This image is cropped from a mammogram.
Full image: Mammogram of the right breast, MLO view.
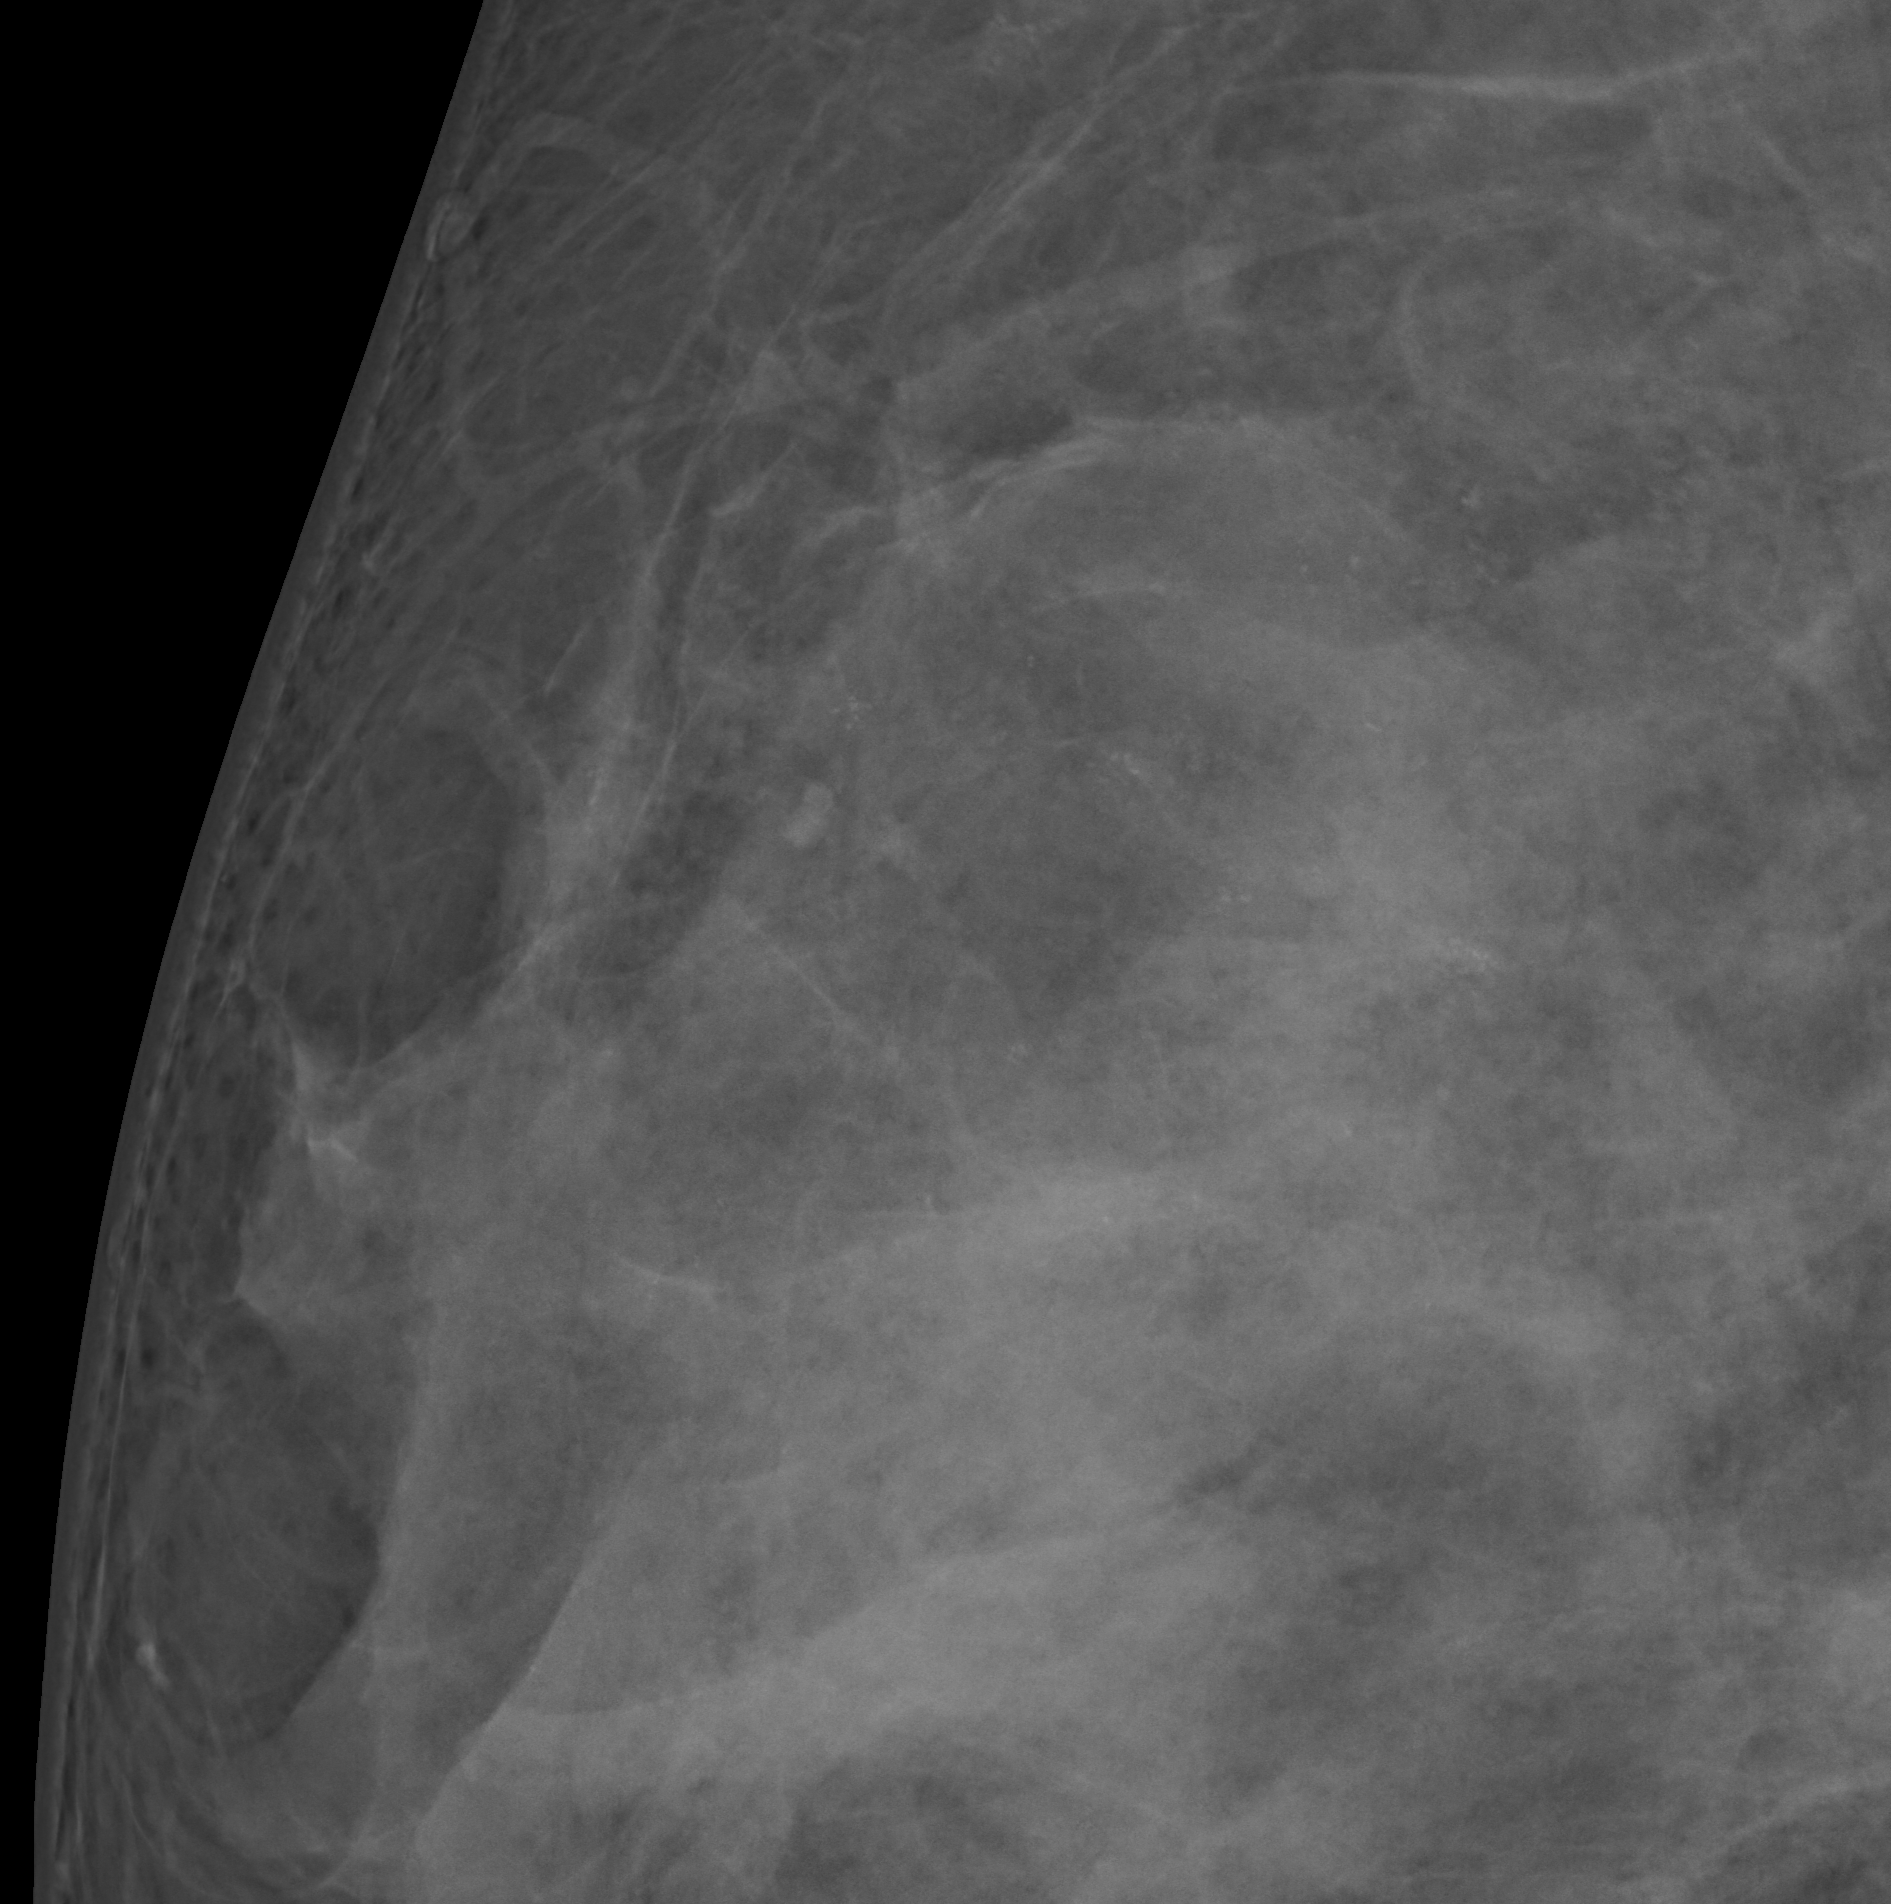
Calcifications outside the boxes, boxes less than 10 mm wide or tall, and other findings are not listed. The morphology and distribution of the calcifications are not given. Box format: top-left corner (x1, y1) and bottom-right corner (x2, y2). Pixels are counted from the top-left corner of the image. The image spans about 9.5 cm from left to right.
In the image, one box marks microcalcifications, at {"x1": 686, "y1": 393, "x2": 1639, "y2": 1314}.
The box measures about 48 x 46 mm (width x height).